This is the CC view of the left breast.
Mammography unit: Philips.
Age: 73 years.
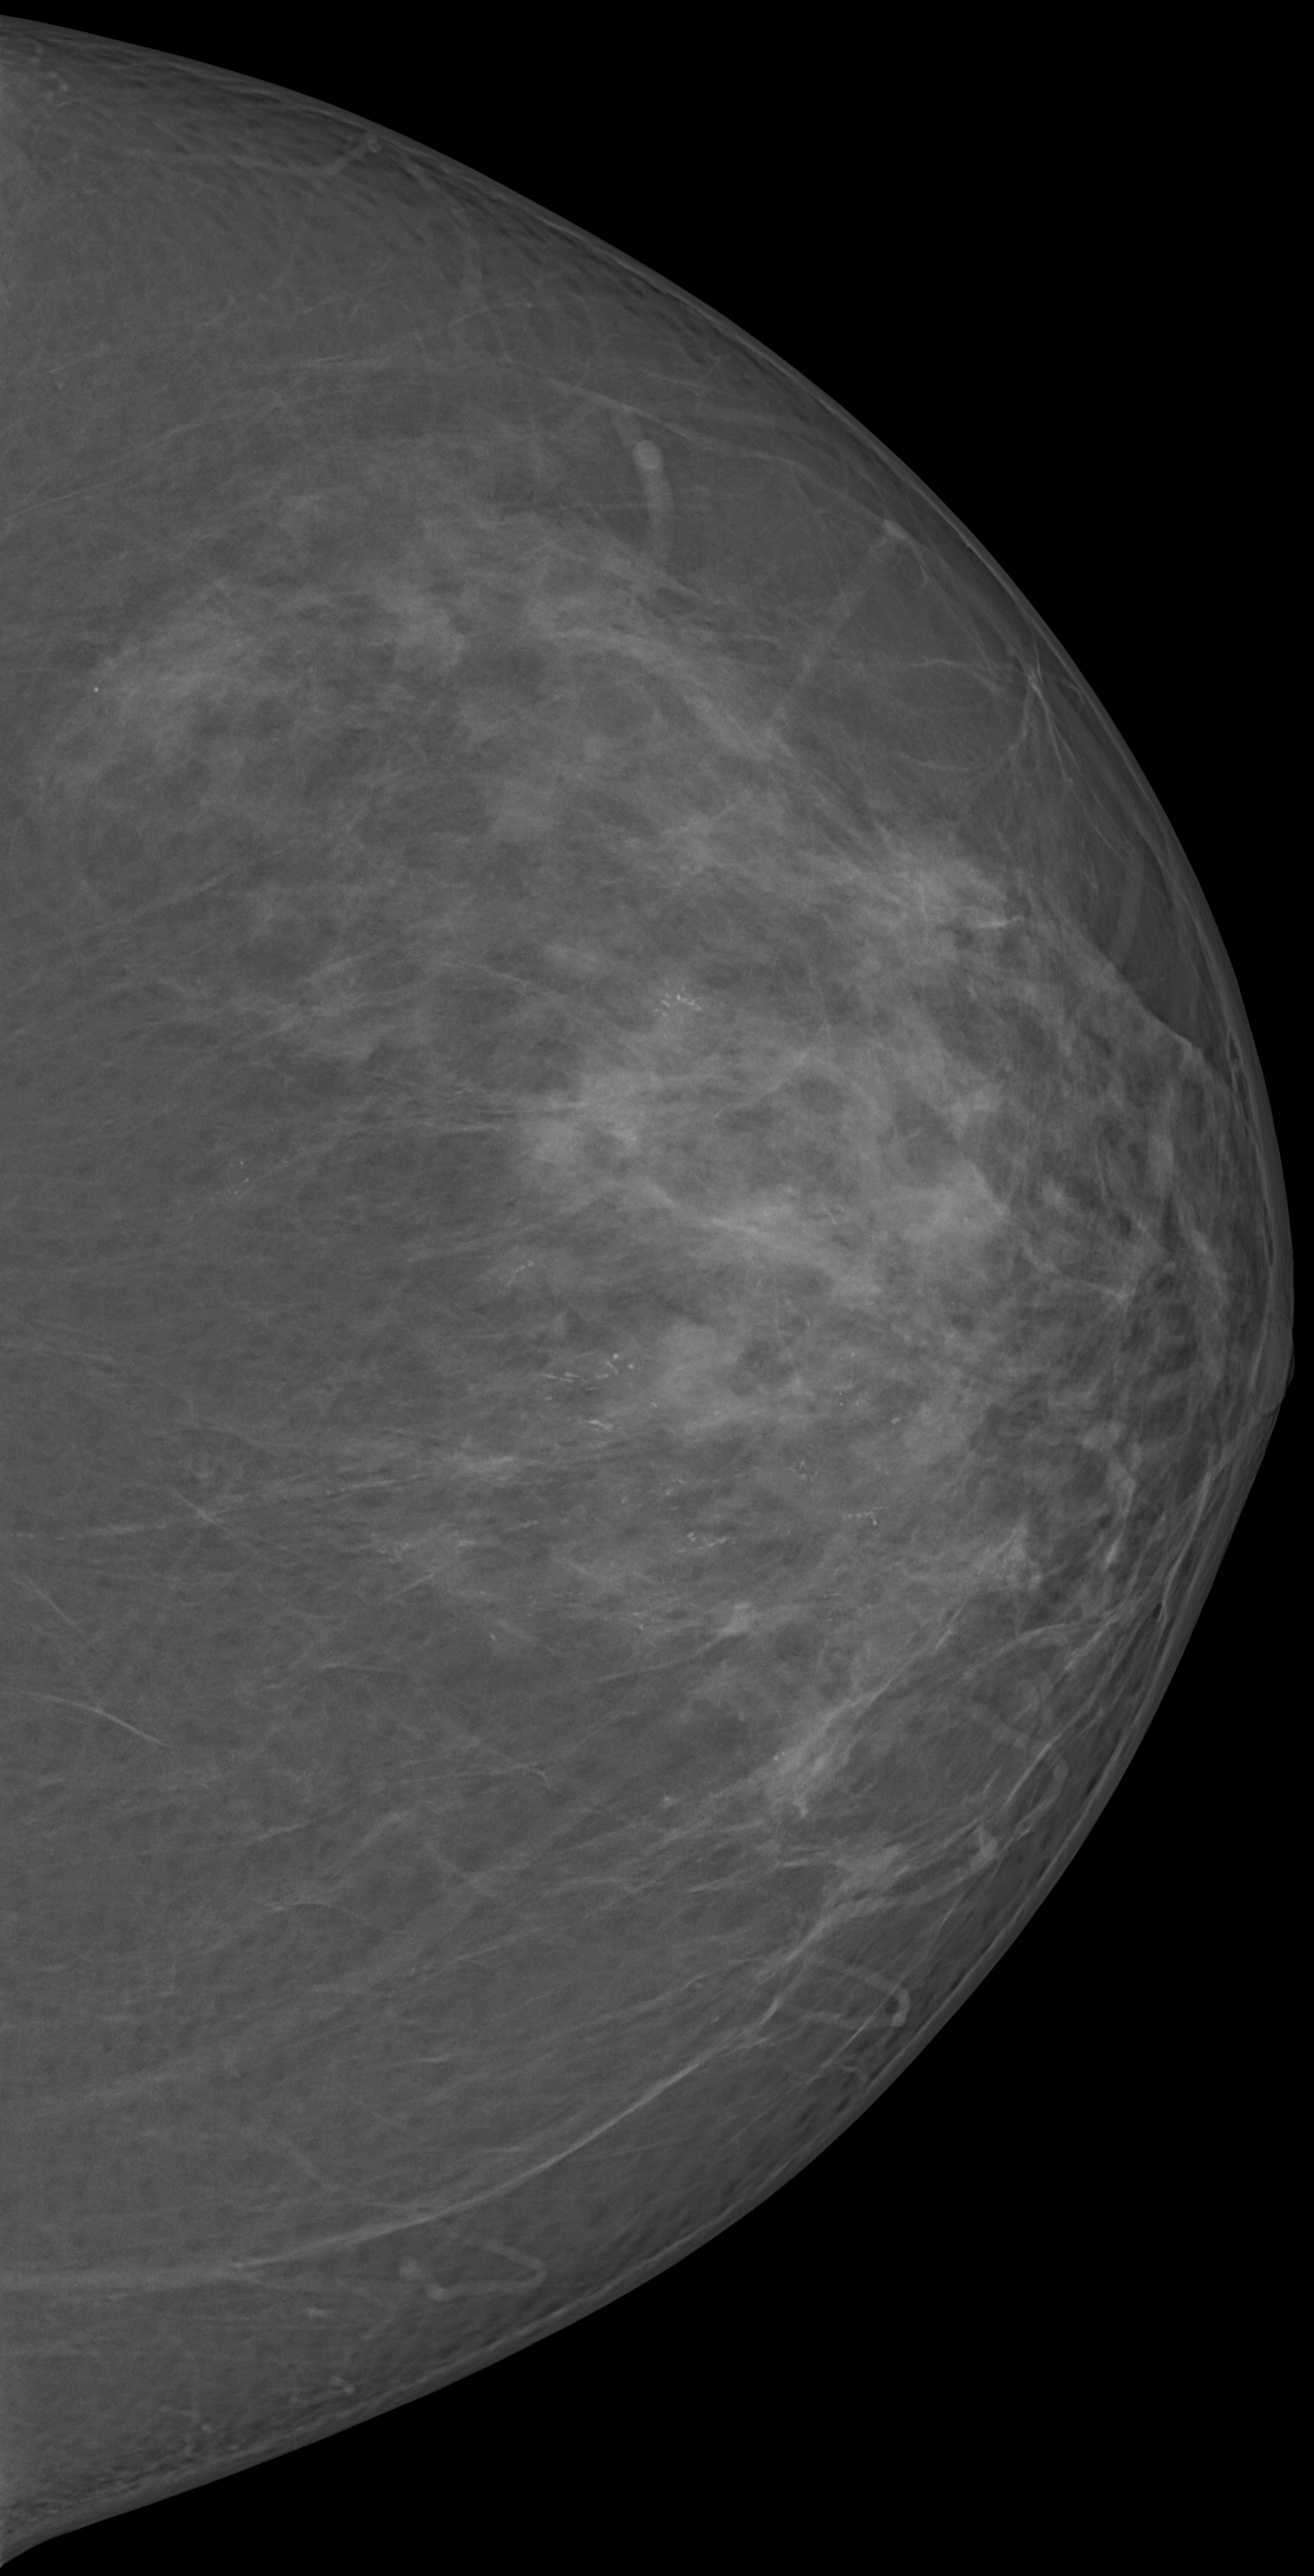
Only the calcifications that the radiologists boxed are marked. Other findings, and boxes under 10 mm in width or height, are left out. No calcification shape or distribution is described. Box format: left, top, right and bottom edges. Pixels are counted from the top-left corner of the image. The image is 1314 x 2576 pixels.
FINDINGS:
Calcifications are marked (one box): (left=188, top=941, right=999, bottom=1798).